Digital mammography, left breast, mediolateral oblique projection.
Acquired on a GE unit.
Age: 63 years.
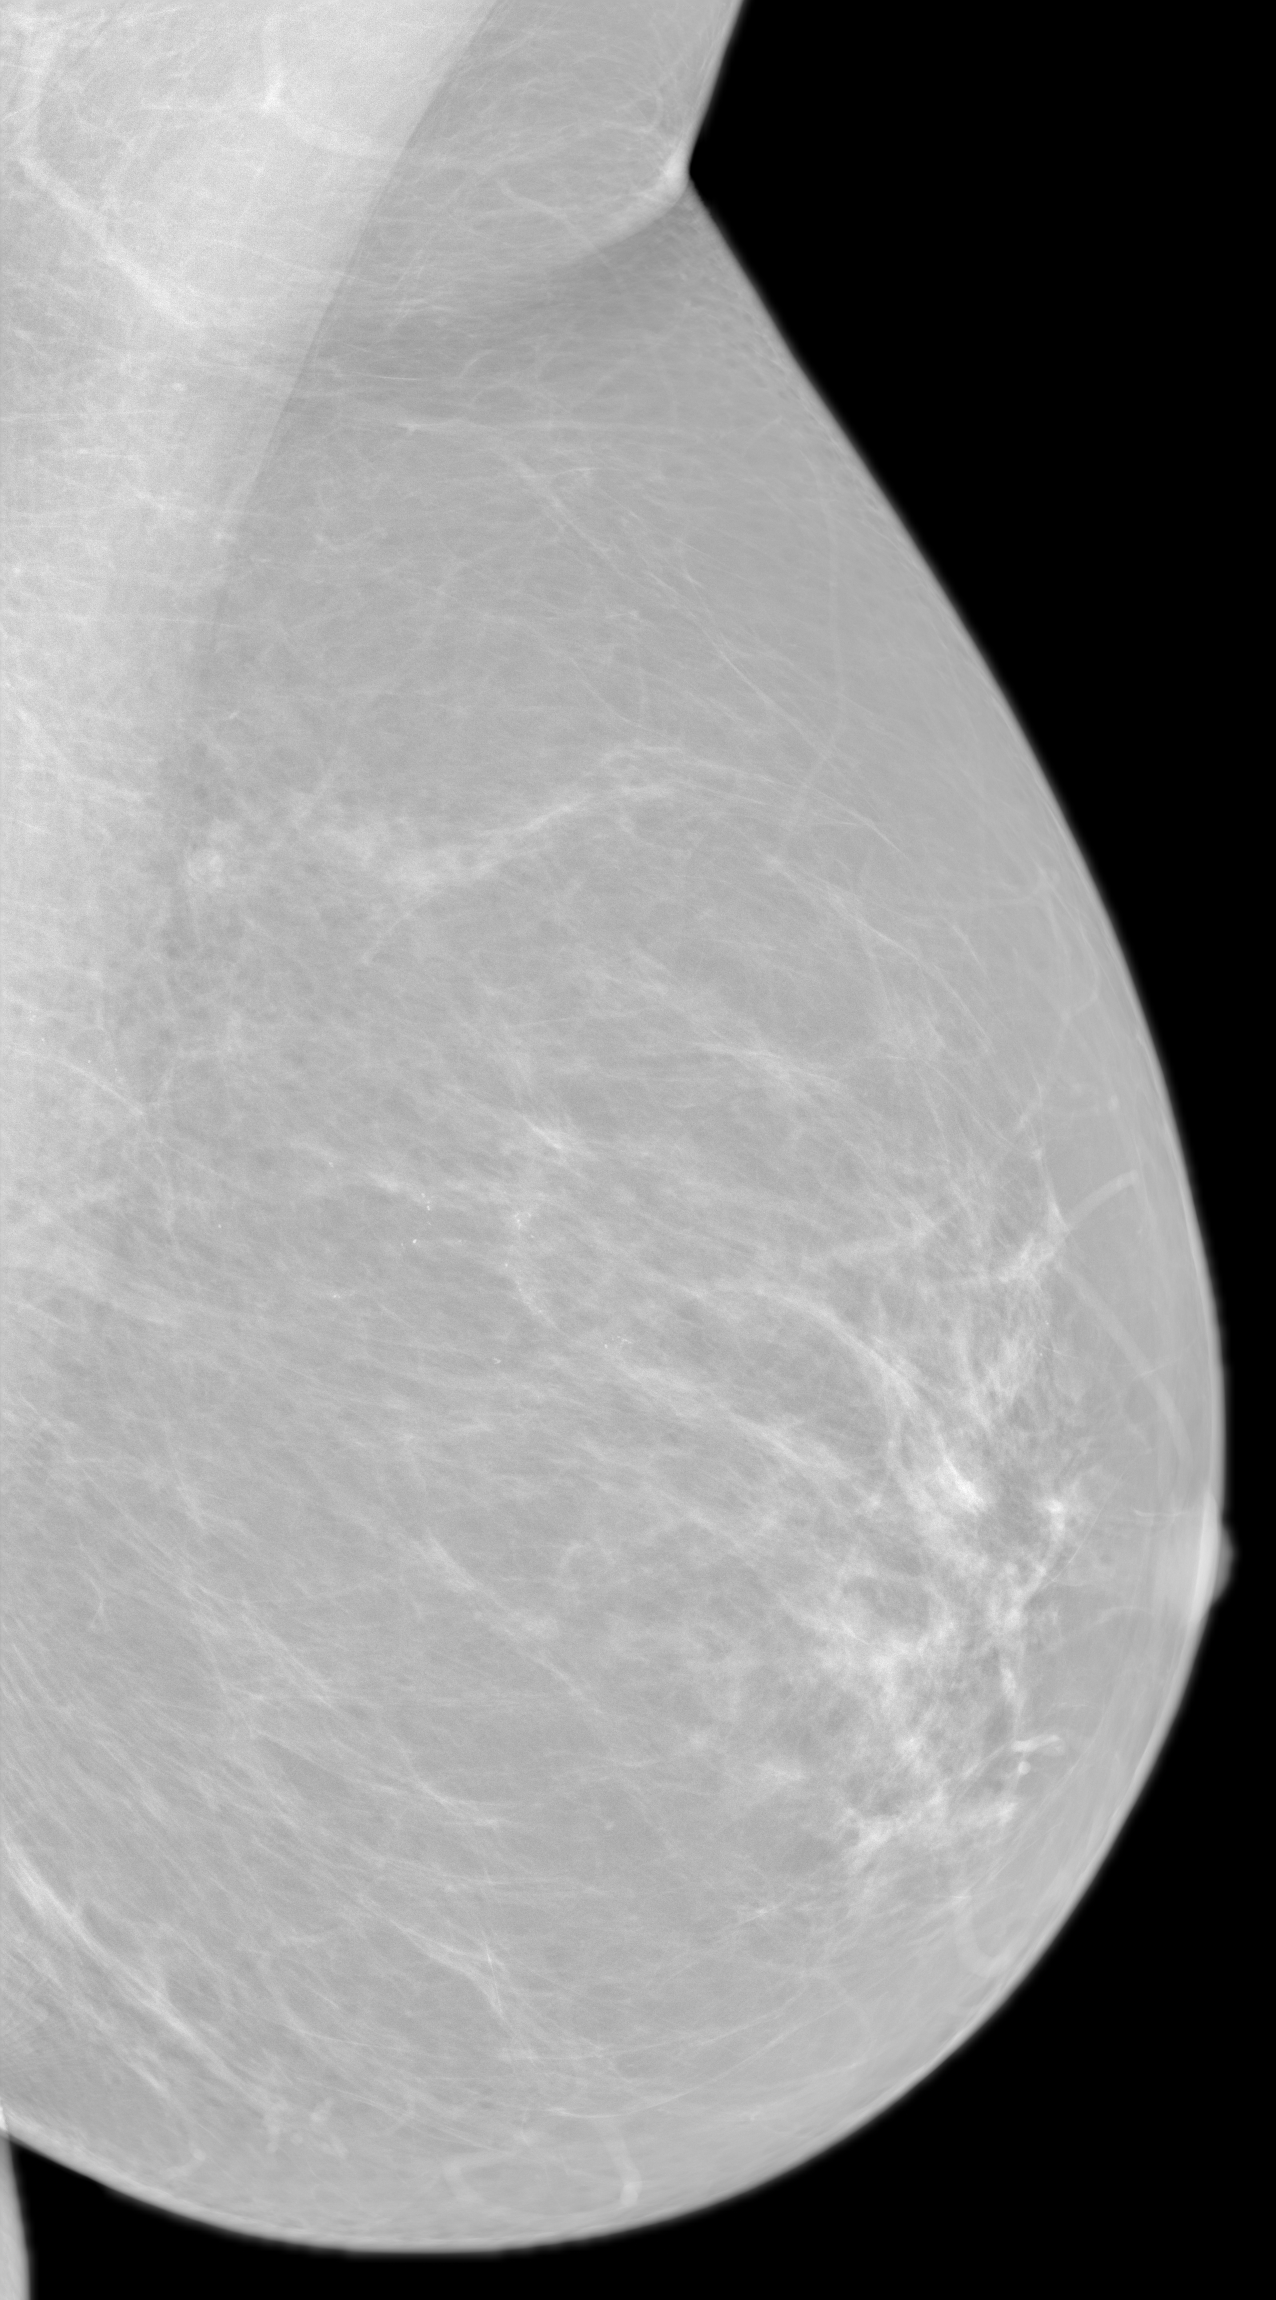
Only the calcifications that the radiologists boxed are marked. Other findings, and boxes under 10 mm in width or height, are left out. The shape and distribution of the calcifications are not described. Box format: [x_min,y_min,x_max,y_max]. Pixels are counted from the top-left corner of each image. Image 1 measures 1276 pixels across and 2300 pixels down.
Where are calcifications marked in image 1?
Calcifications are marked in image 1 (one box): [23,1020,680,1380].
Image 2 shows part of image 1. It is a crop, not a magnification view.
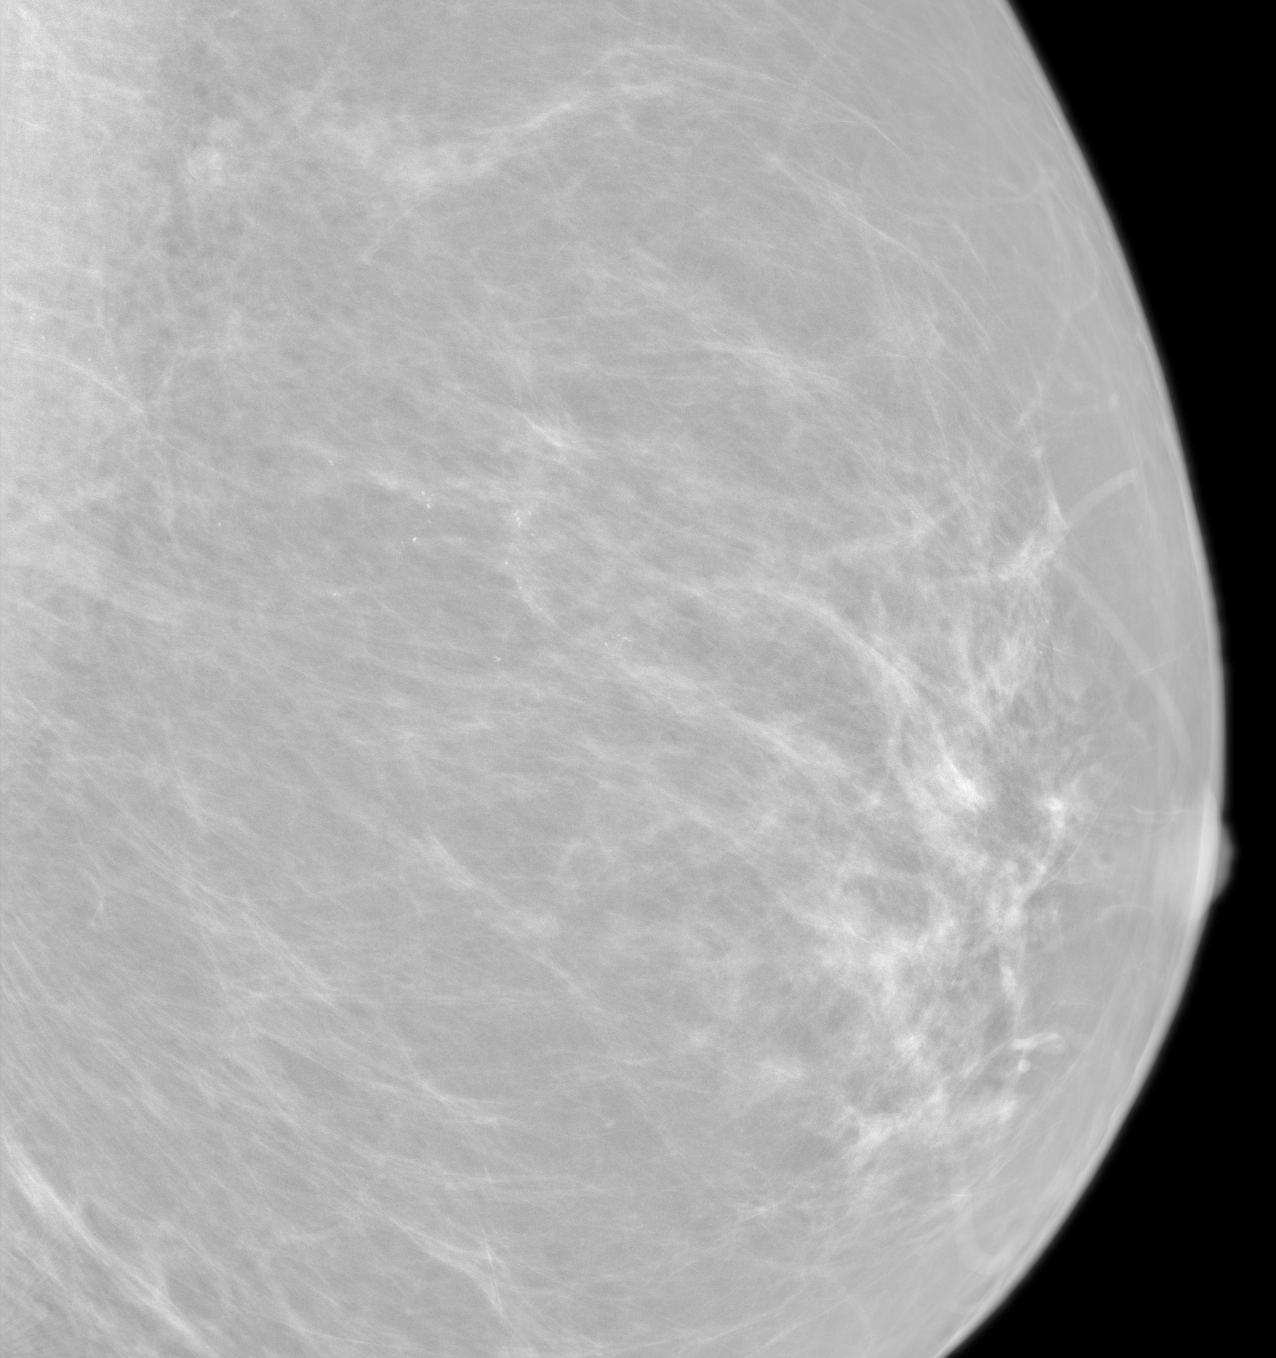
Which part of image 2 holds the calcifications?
The marked calcifications lie within [23,318,680,678] in image 2.